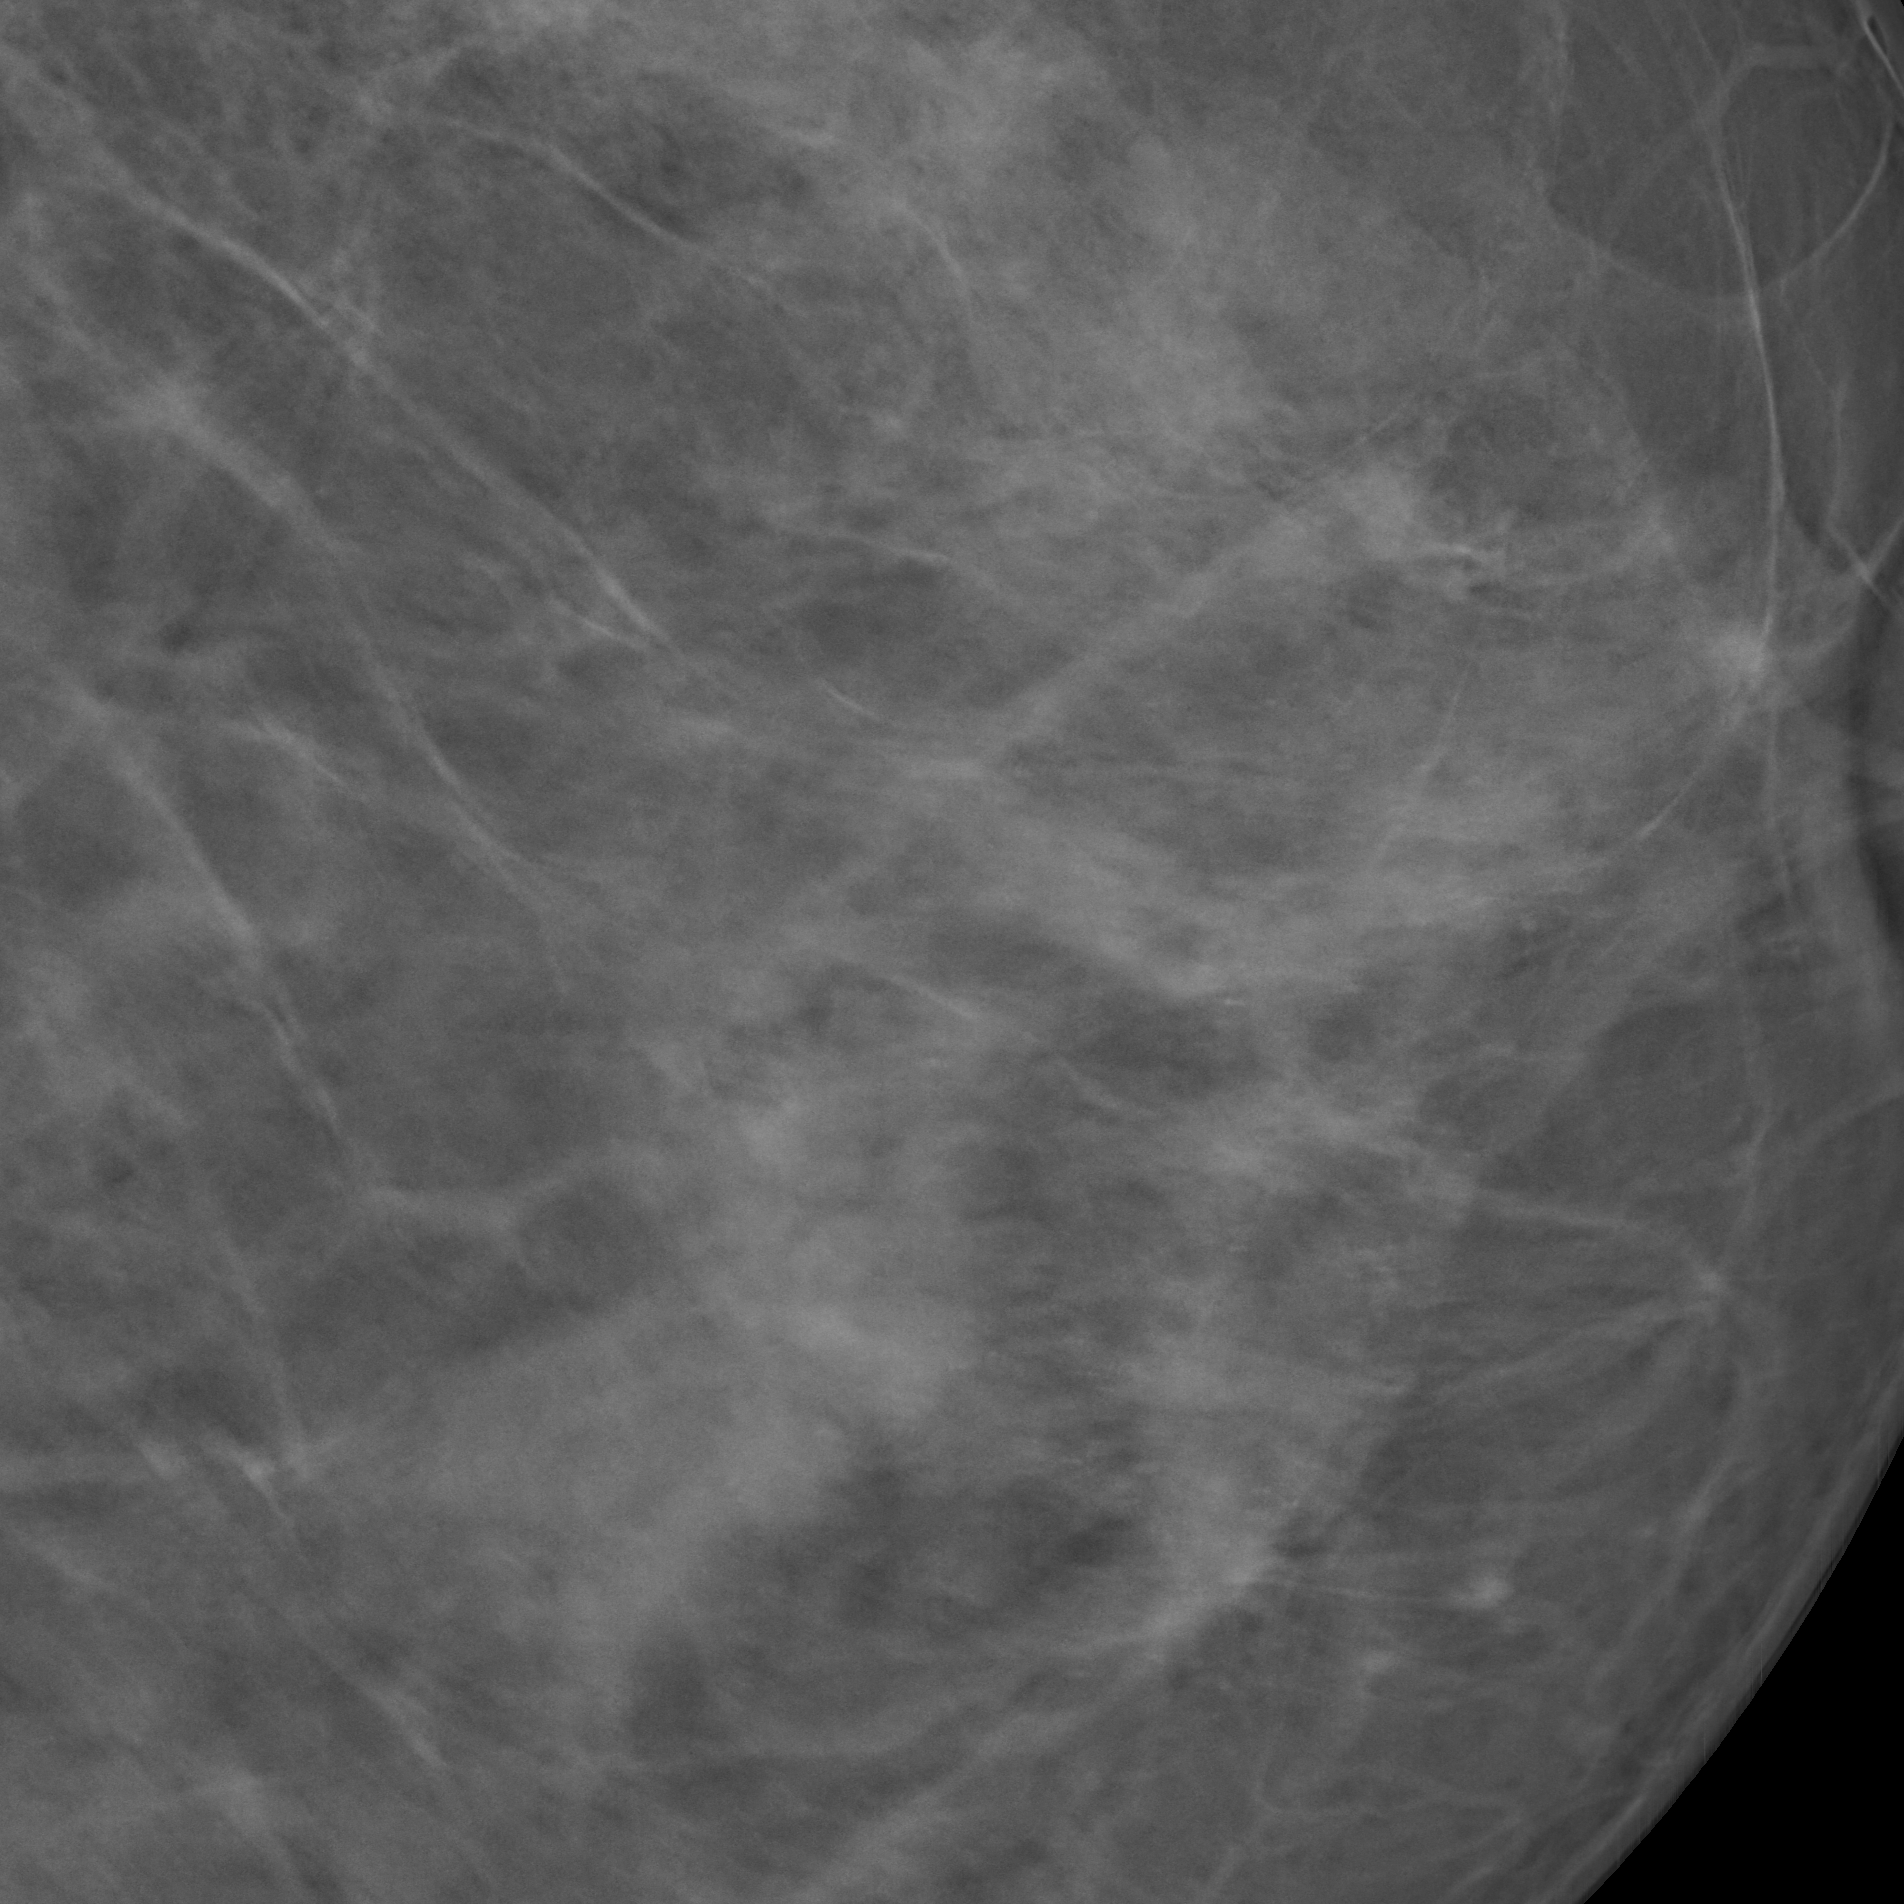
Close-up crop from a mammogram.
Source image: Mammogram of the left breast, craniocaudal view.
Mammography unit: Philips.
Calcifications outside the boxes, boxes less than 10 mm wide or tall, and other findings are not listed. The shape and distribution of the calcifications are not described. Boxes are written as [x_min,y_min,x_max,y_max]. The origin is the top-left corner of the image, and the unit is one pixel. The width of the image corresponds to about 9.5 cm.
{"finding": "calcifications", "boxes": [[681,928,1409,1674]], "box_sizes": ["36 x 37 mm"]}